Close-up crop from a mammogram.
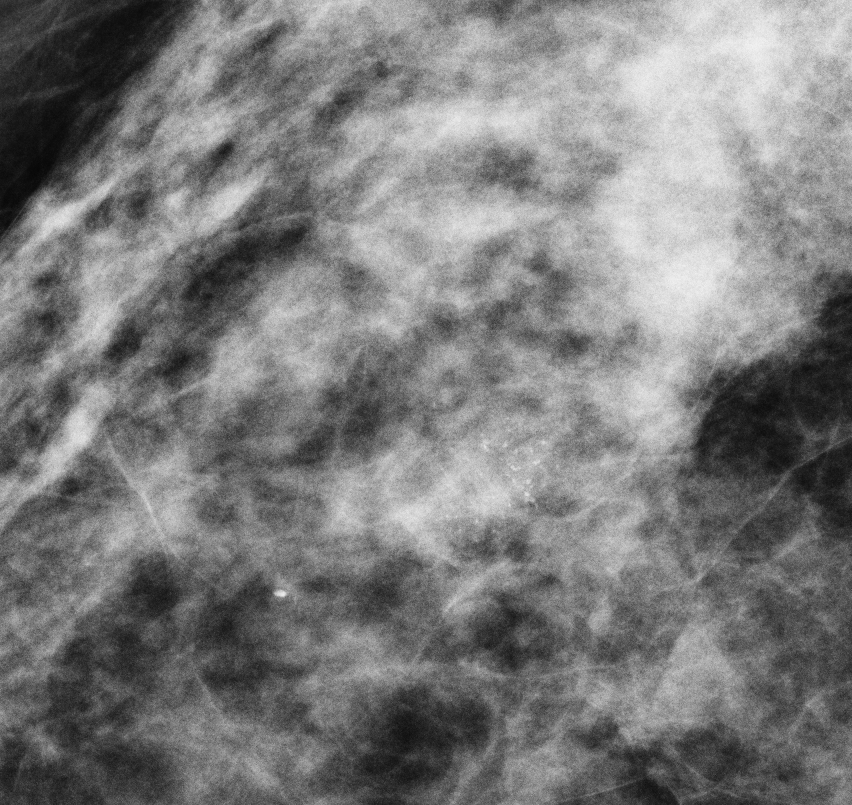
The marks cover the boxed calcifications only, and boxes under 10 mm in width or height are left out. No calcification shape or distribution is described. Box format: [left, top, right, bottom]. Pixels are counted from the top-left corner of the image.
The radiologists marked calcifications: [412, 408, 591, 563].